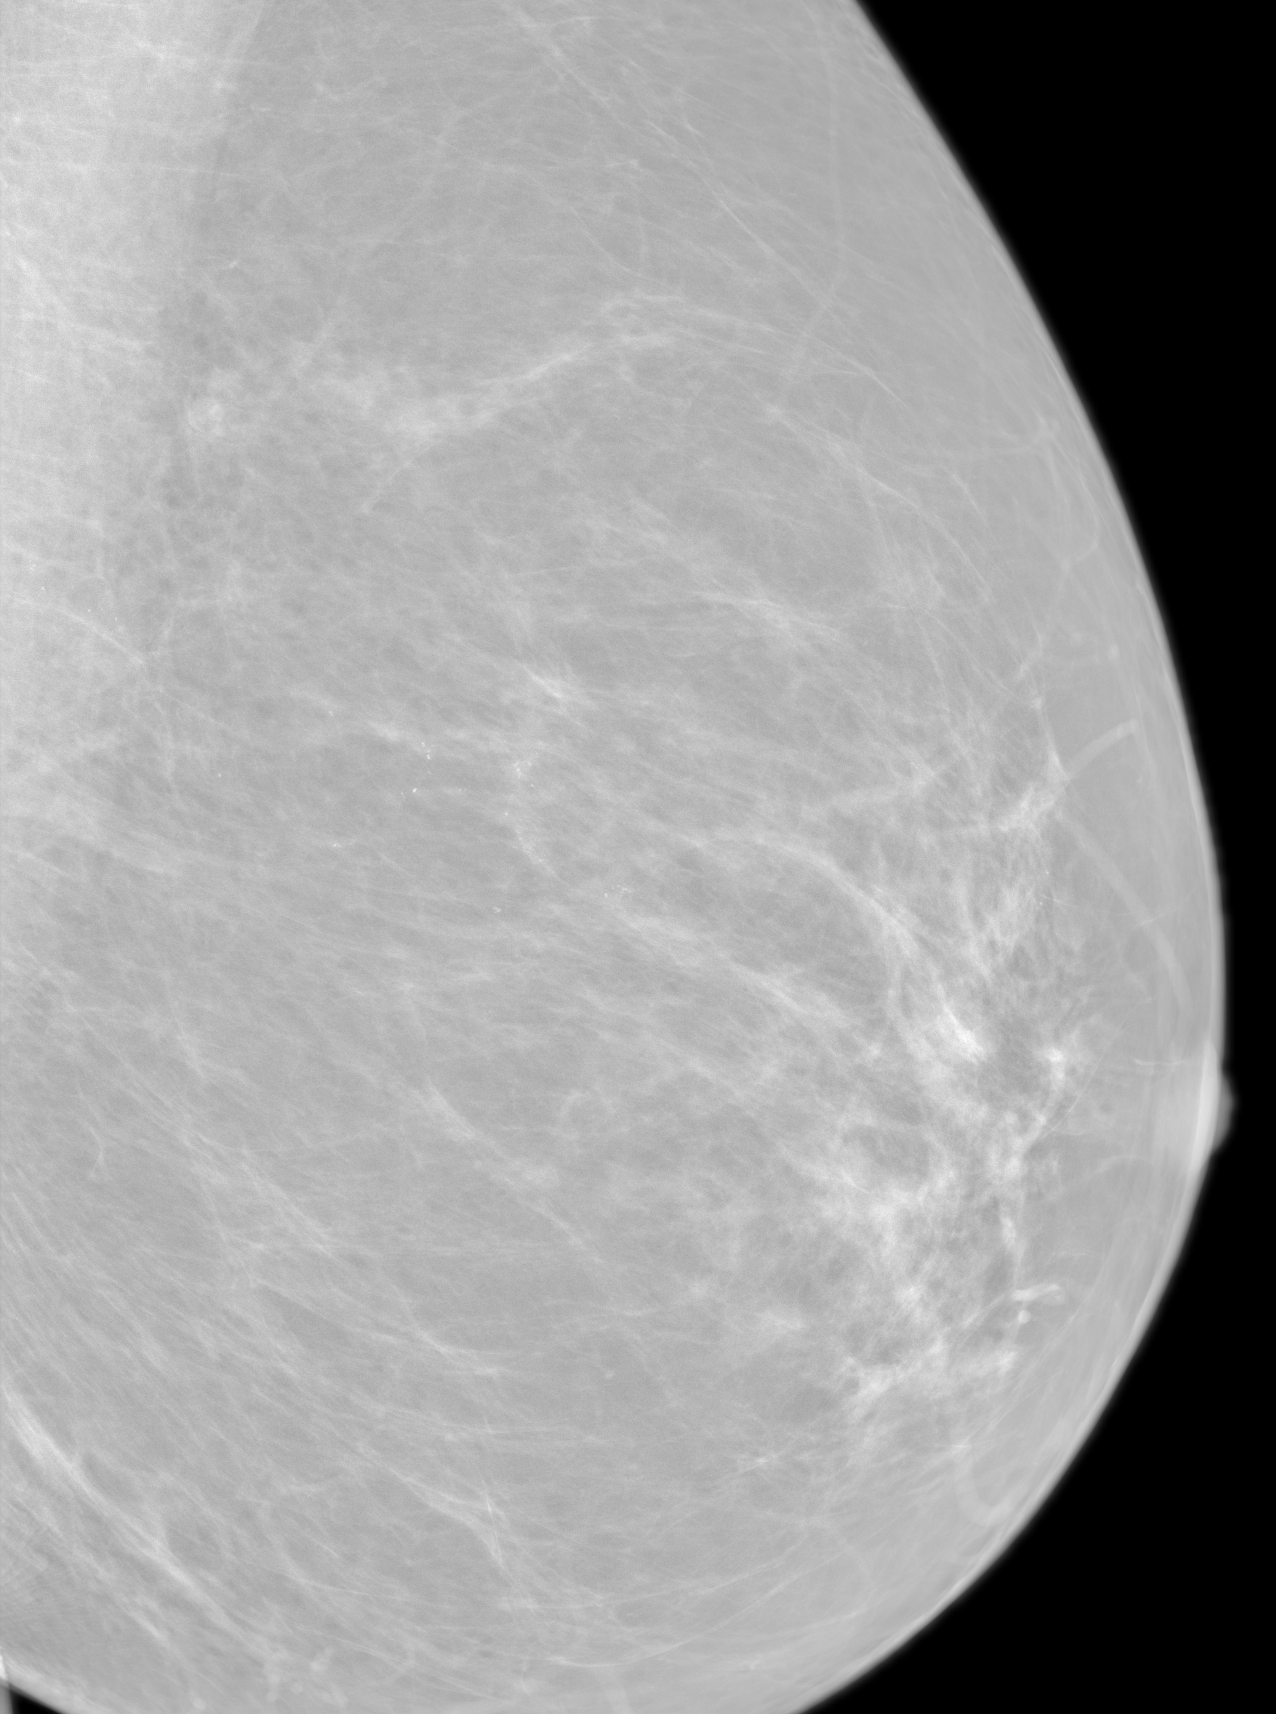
This image is cropped from a mammogram.
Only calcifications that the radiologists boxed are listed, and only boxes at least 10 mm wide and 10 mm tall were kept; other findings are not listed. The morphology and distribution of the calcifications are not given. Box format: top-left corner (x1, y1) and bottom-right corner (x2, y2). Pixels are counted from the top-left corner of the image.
{"finding": "calcifications", "boxes": [{"x1": 23, "y1": 569, "x2": 680, "y2": 929}]}